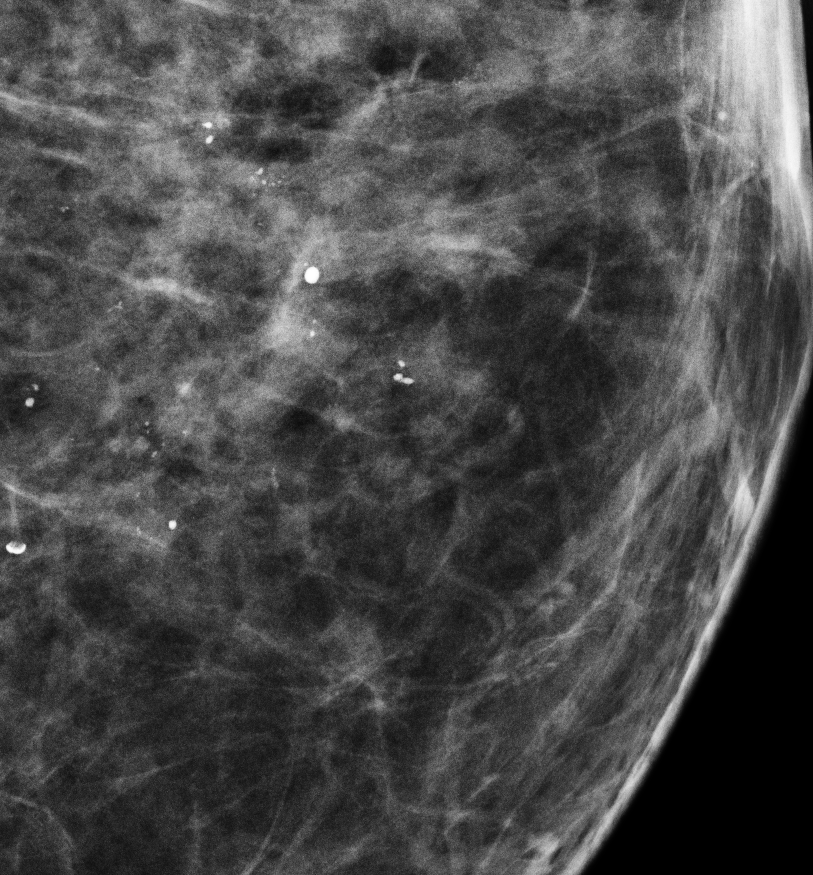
Cropped detail of a digital mammogram.
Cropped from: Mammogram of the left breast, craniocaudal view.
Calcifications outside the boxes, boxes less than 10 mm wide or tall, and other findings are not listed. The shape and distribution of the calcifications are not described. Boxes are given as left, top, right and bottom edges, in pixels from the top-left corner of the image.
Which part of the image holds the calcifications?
In the image, one box marks microcalcifications, at {"left": 72, "top": 368, "right": 232, "bottom": 580}.